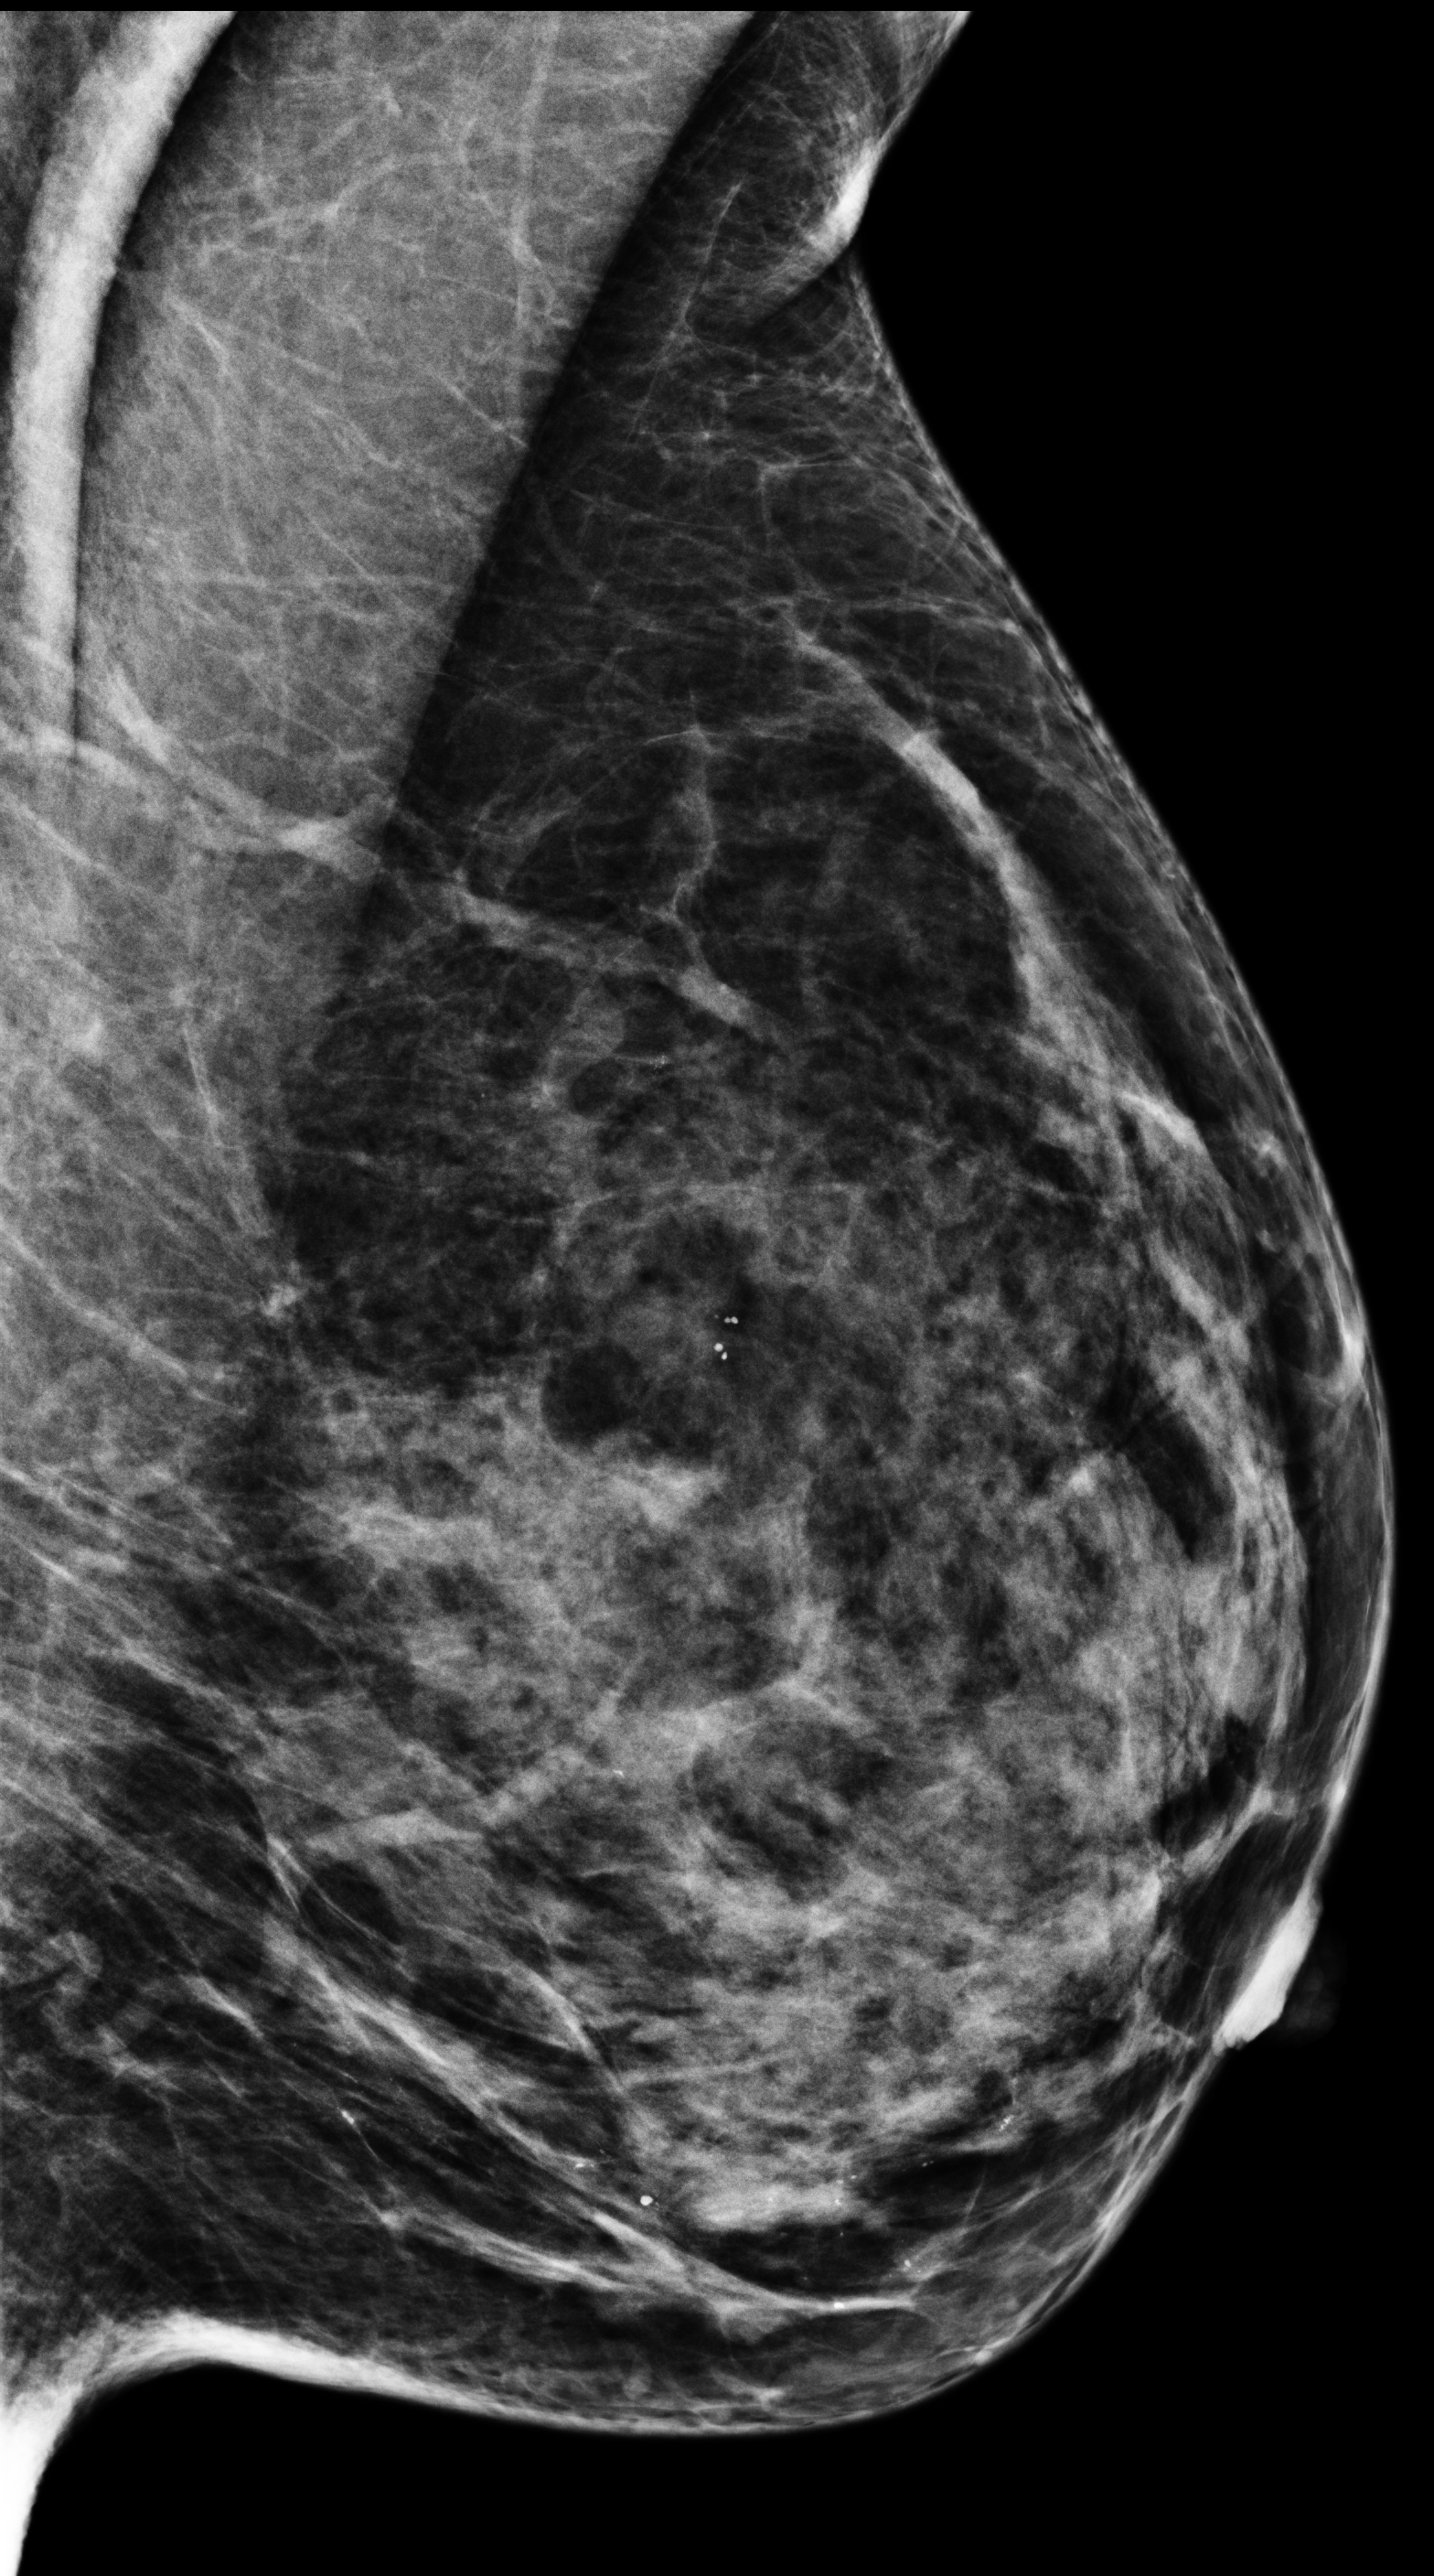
Examination: mammography. Left breast, mediolateral oblique (MLO) view.
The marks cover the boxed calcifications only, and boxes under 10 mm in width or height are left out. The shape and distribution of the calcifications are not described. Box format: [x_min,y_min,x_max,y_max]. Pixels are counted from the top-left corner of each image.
{"image": 1, "finding": "calcifications", "boxes": [[265,1981,493,2185], [722,2112,1031,2312]]}
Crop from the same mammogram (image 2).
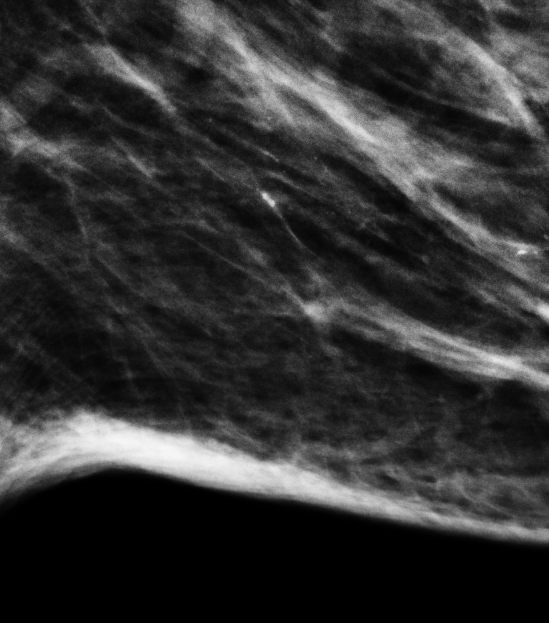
{"image": 2, "finding": "calcifications", "boxes": [[178,51,427,274]]}
{"image": 2, "shows_boxes_of_image_1": "first"}
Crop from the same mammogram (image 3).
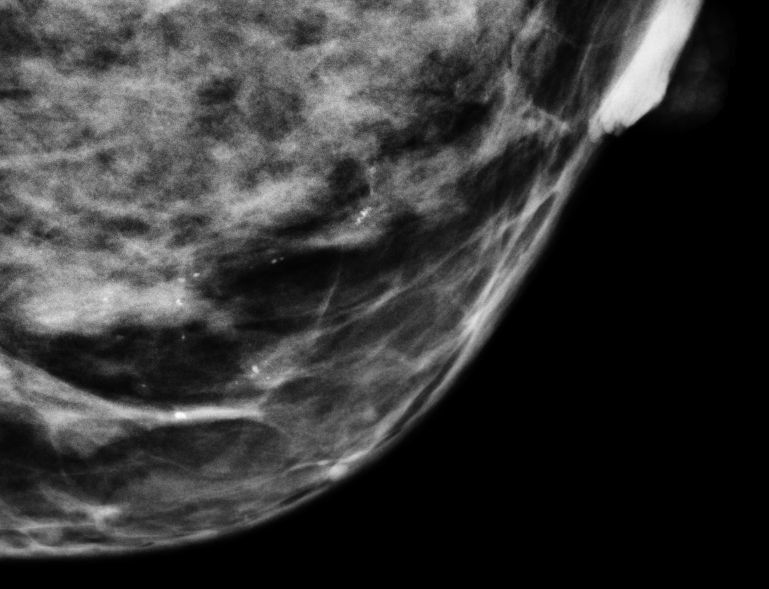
{"image": 3, "finding": "calcifications", "boxes": [[52,204,390,422]]}
{"image": 3, "shows_boxes_of_image_1": "second"}